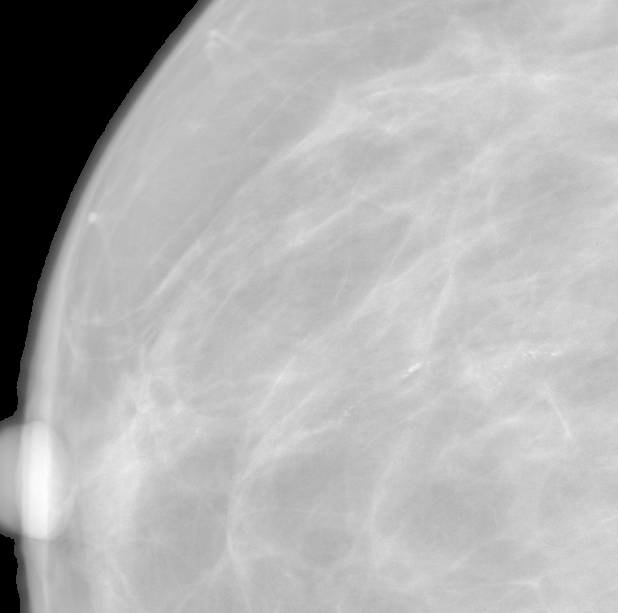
Part of a mammogram, cropped from the full view.
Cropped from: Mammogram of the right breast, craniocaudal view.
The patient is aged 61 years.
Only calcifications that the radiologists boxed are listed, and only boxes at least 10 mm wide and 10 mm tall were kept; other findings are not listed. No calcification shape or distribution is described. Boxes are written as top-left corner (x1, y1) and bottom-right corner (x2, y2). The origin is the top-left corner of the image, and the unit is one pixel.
Marked: calcifications, at (x1=366, y1=324, x2=581, y2=438).